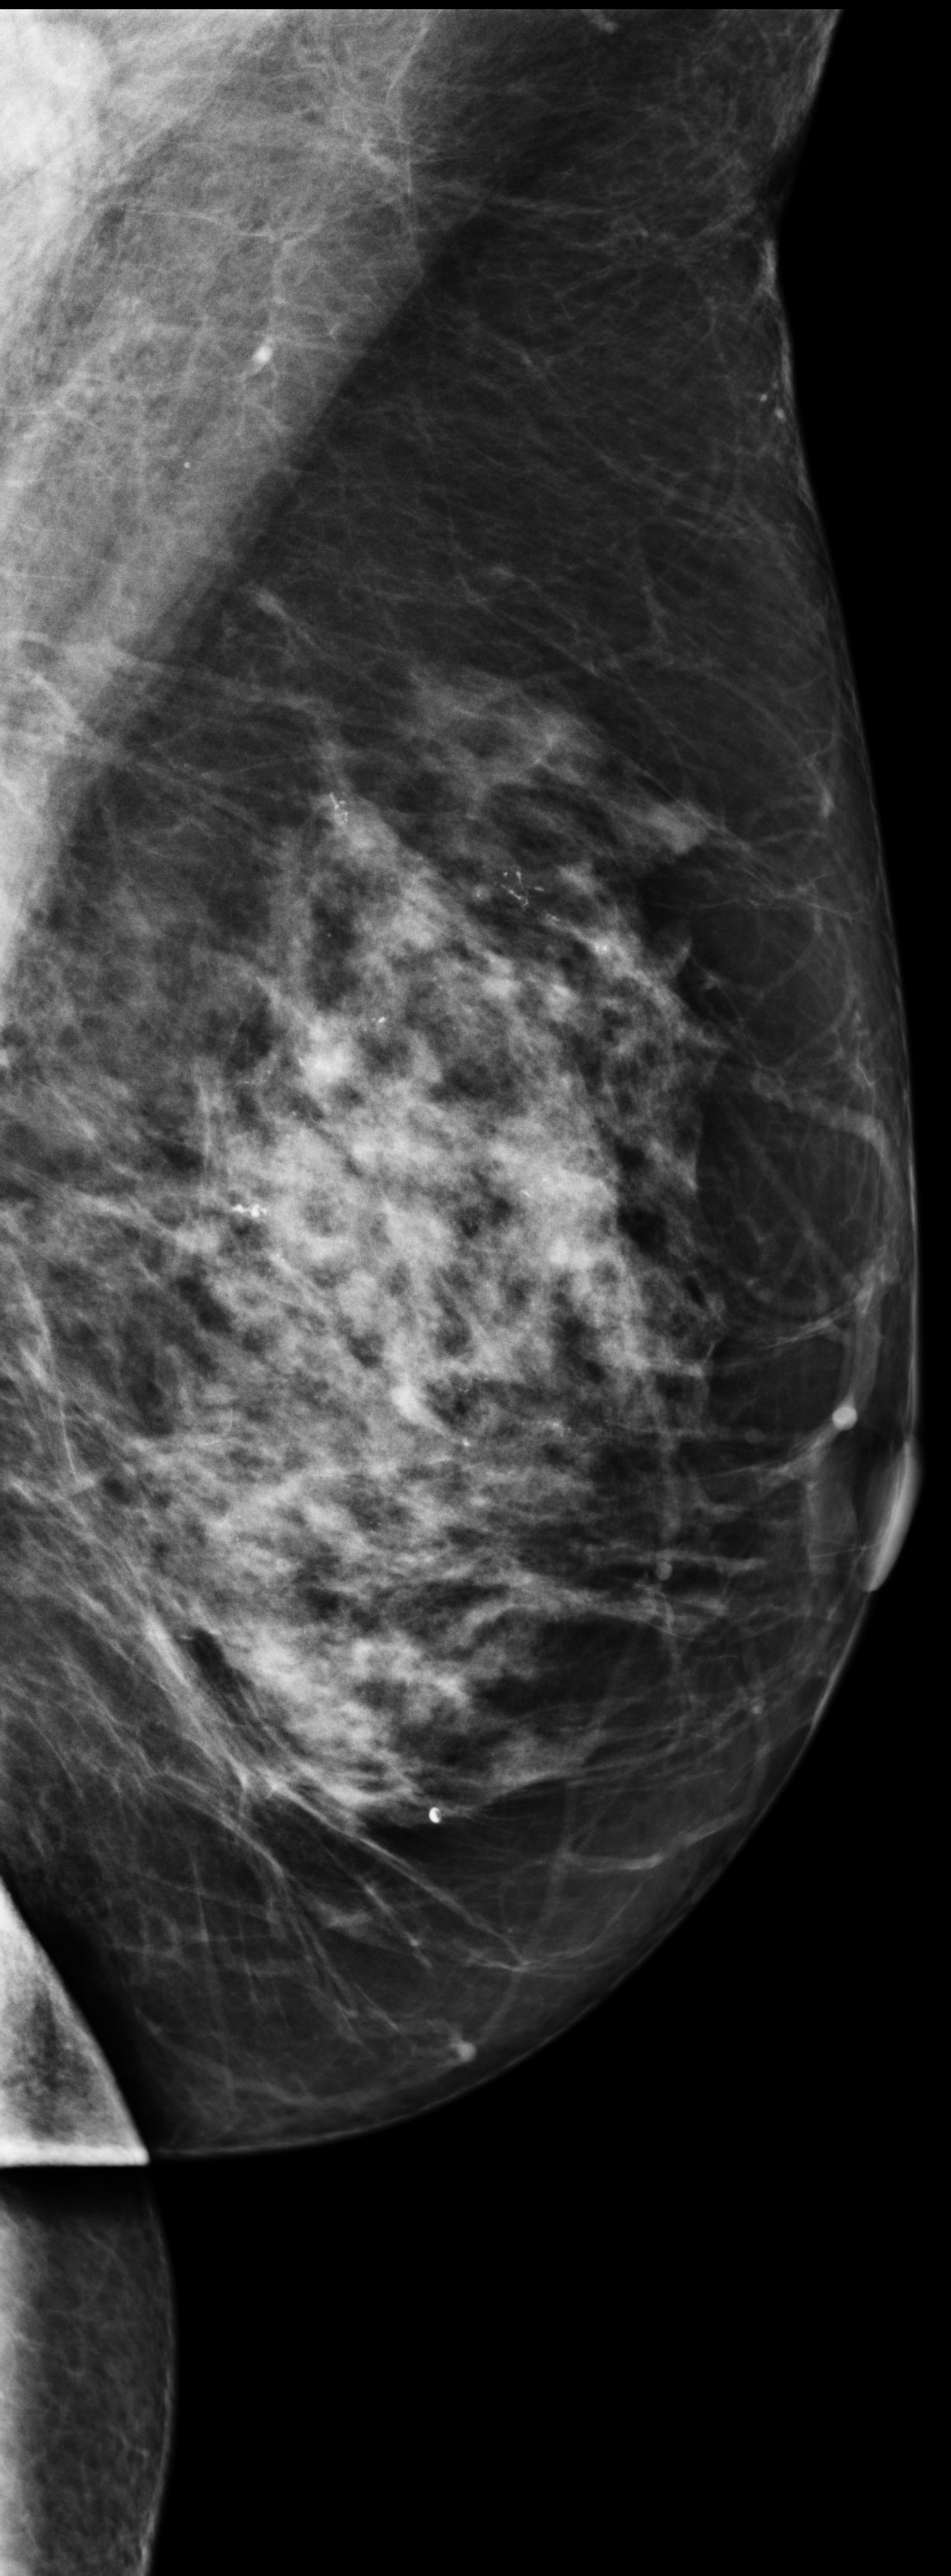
Digital mammography, left breast, mediolateral oblique projection.
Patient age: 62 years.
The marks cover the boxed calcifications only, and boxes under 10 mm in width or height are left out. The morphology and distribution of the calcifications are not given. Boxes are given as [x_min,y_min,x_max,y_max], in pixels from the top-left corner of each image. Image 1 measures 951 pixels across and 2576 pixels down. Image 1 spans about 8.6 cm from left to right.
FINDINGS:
Marked in image 1: calcifications, at [166,773,644,1251].
Size of the box: about 43 x 43 mm (width x height).
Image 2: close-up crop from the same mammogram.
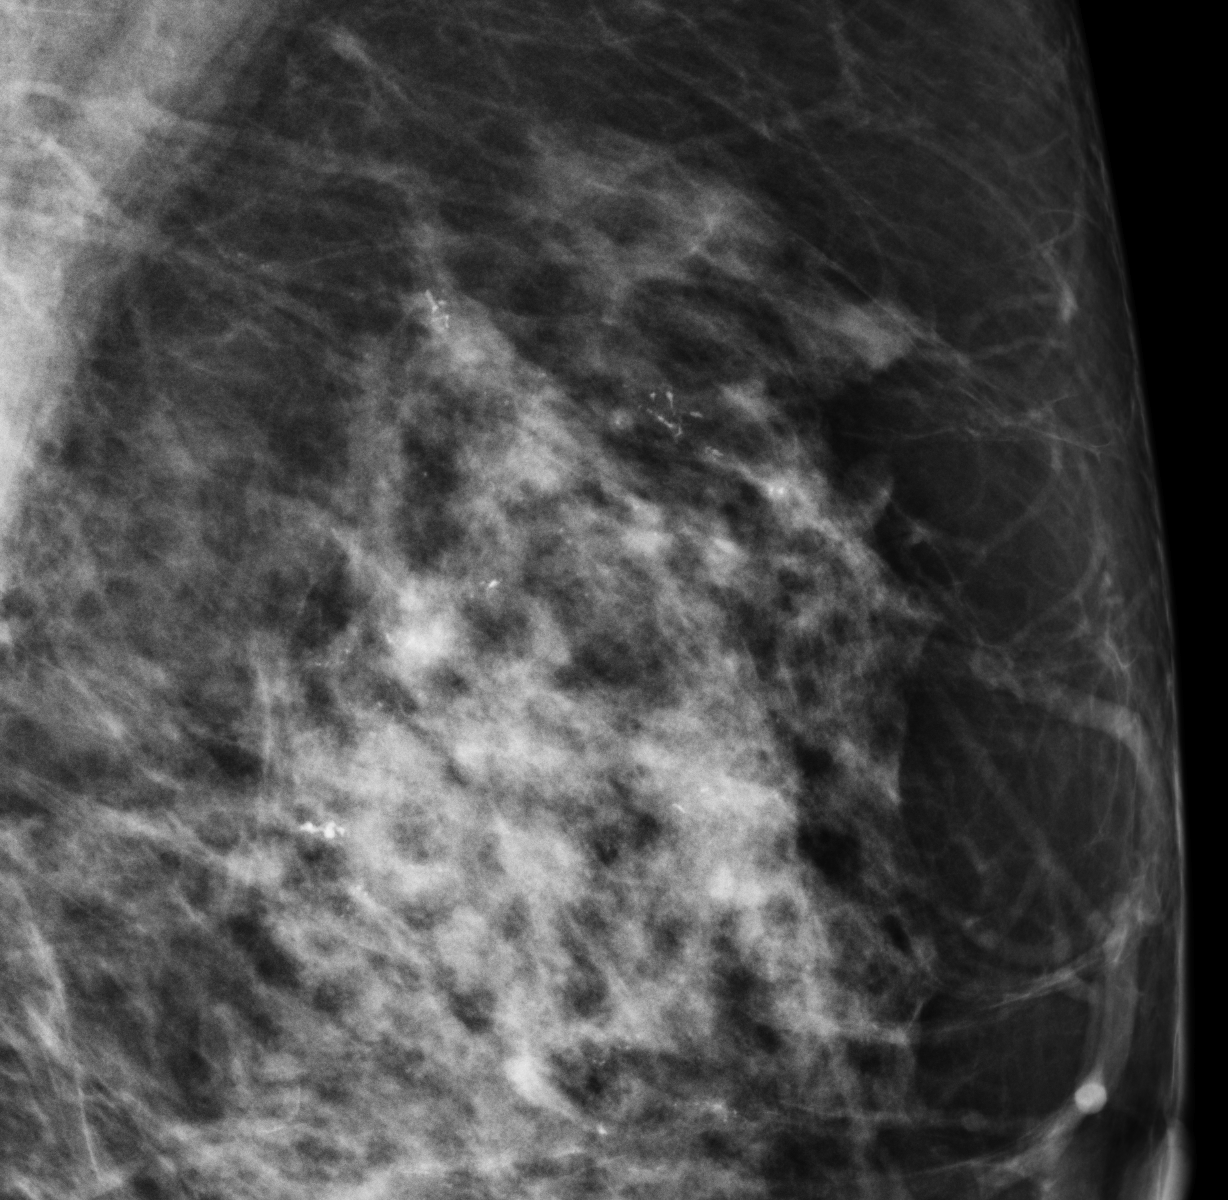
The radiologists marked calcifications in image 2: [214,265,831,882].